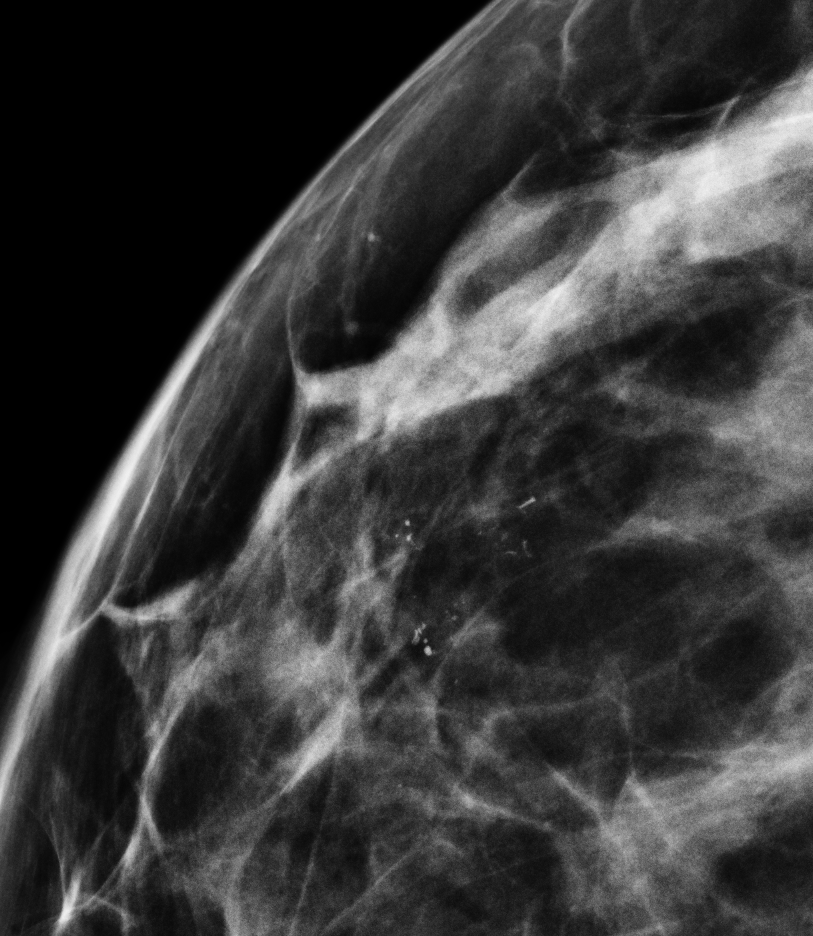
Cropped detail of a digital mammogram.
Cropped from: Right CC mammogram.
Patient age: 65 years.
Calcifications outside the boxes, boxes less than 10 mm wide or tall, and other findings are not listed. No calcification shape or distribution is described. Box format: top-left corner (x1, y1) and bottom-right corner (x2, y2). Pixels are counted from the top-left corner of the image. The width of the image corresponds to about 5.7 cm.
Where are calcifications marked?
Marked: microcalcifications, at {"x1": 382, "y1": 470, "x2": 550, "y2": 680}.
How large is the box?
The box measures about 12 x 15 mm (width x height).